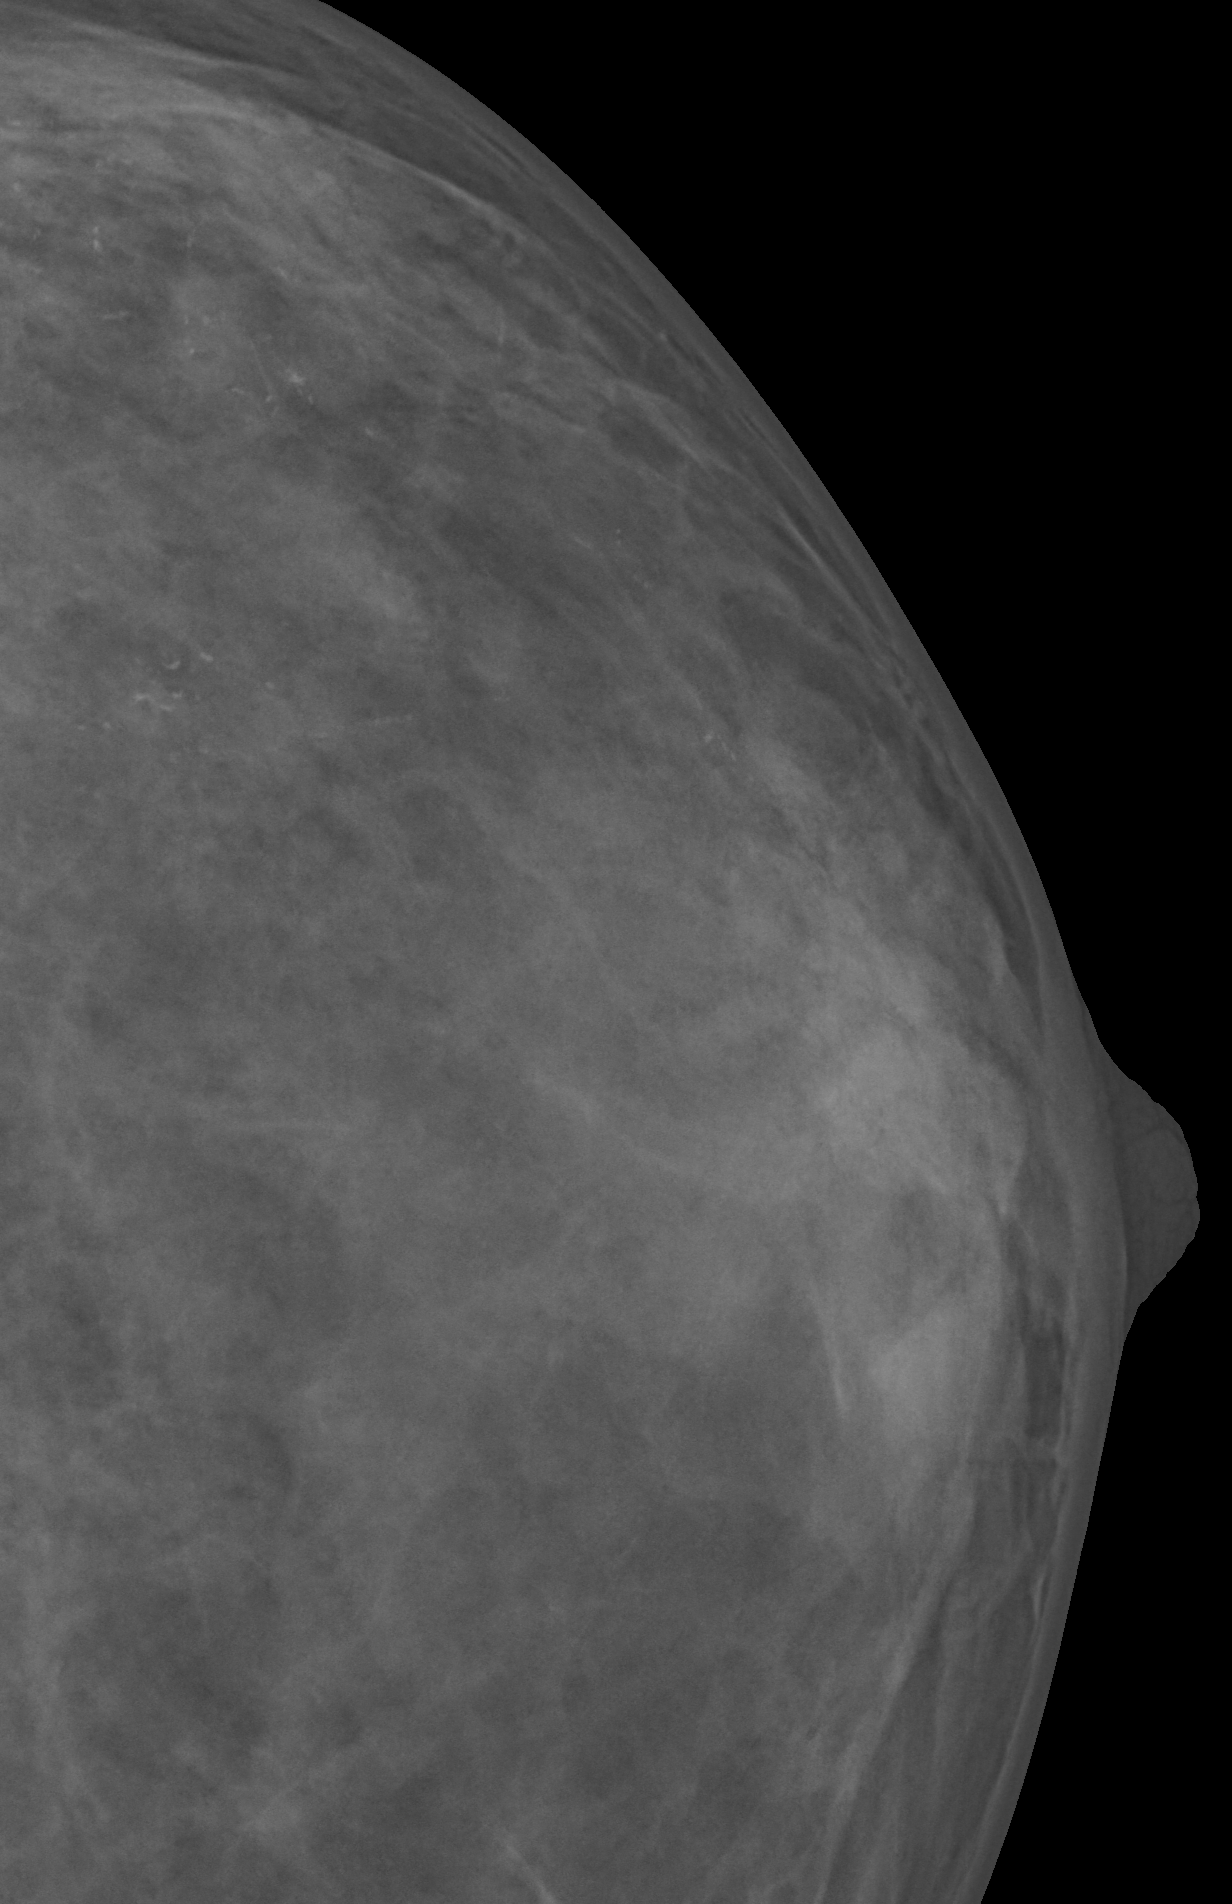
This image is cropped from a mammogram.
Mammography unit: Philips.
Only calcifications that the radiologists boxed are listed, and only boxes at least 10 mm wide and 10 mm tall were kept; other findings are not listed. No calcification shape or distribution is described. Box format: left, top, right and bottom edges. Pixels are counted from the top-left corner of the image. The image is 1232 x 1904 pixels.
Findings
The radiologists marked microcalcifications: (left=17, top=76, right=833, bottom=872).